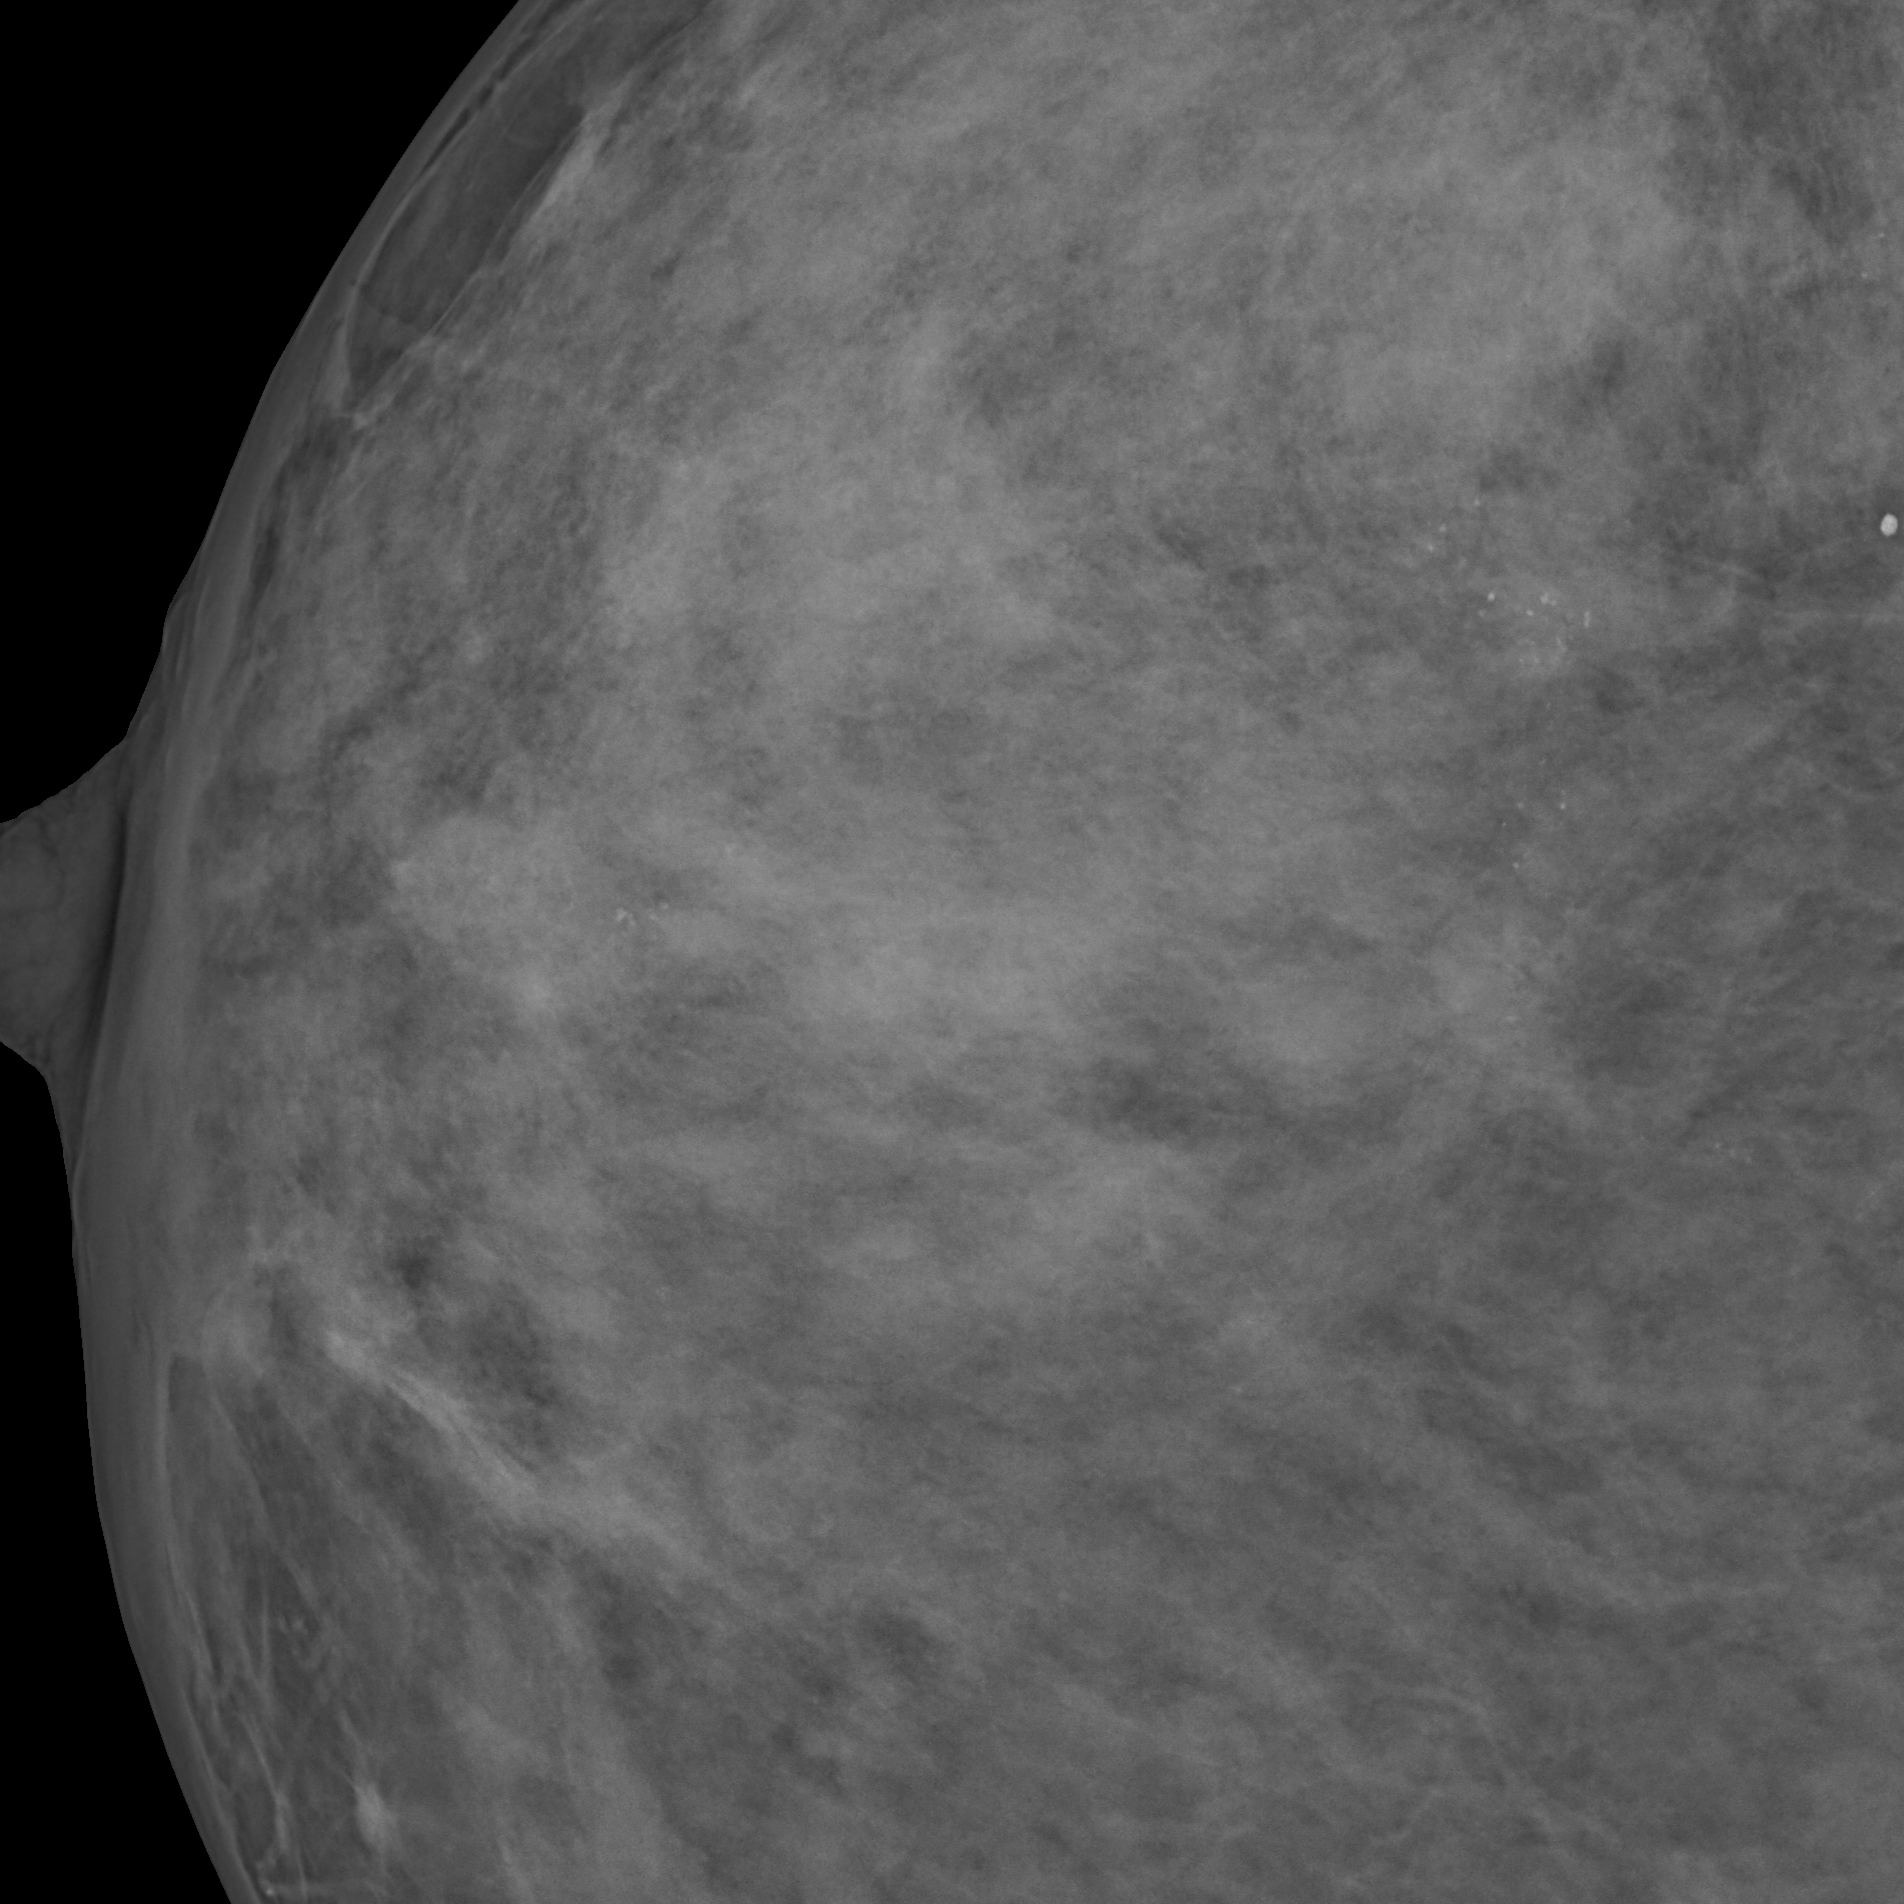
Close-up crop from a mammogram.
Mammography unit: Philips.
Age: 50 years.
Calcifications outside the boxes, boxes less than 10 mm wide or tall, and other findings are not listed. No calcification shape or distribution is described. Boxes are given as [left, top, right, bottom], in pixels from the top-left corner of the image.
In the image, one box marks microcalcifications, at [561, 444, 1605, 1090].